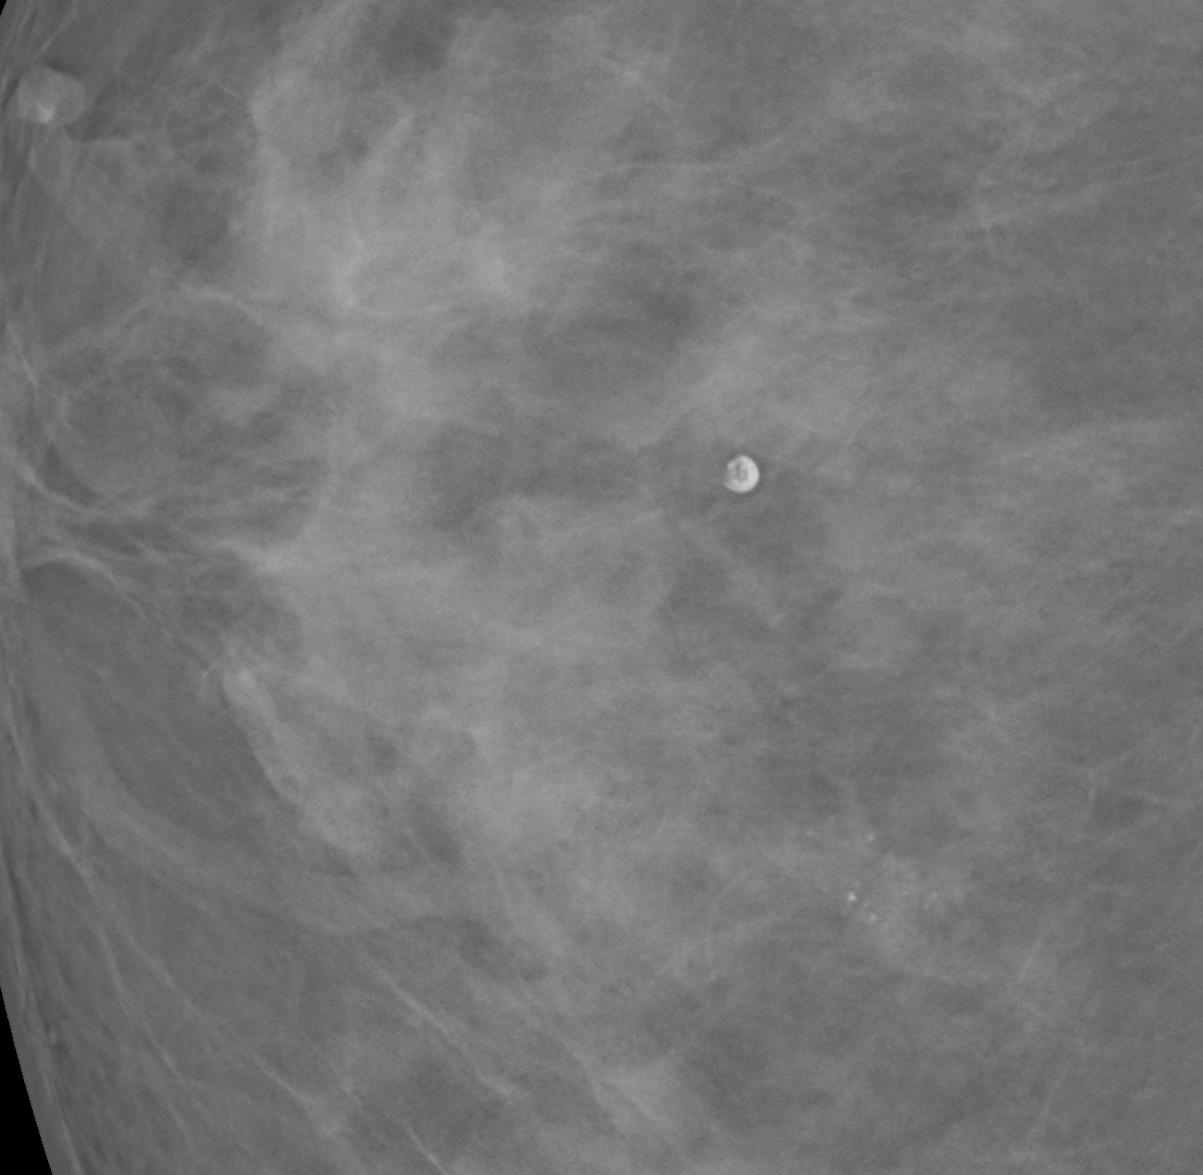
Cropped detail of a digital mammogram.
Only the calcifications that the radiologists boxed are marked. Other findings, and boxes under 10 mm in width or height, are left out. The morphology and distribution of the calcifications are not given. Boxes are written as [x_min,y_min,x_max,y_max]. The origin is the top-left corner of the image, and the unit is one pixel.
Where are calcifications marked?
Calcifications are marked (one box): [746,810,1013,1016].